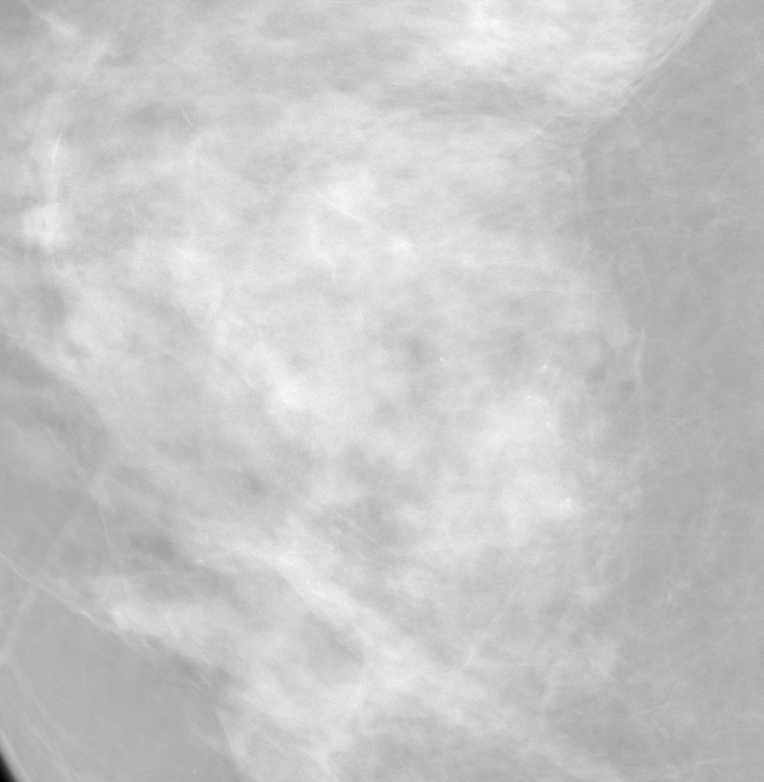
Part of a mammogram, cropped from the full view.
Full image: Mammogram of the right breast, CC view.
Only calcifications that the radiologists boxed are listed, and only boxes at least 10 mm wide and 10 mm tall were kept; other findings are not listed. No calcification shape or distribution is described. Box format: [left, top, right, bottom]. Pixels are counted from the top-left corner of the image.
In the image, one box marks calcifications, at [492, 319, 638, 533].